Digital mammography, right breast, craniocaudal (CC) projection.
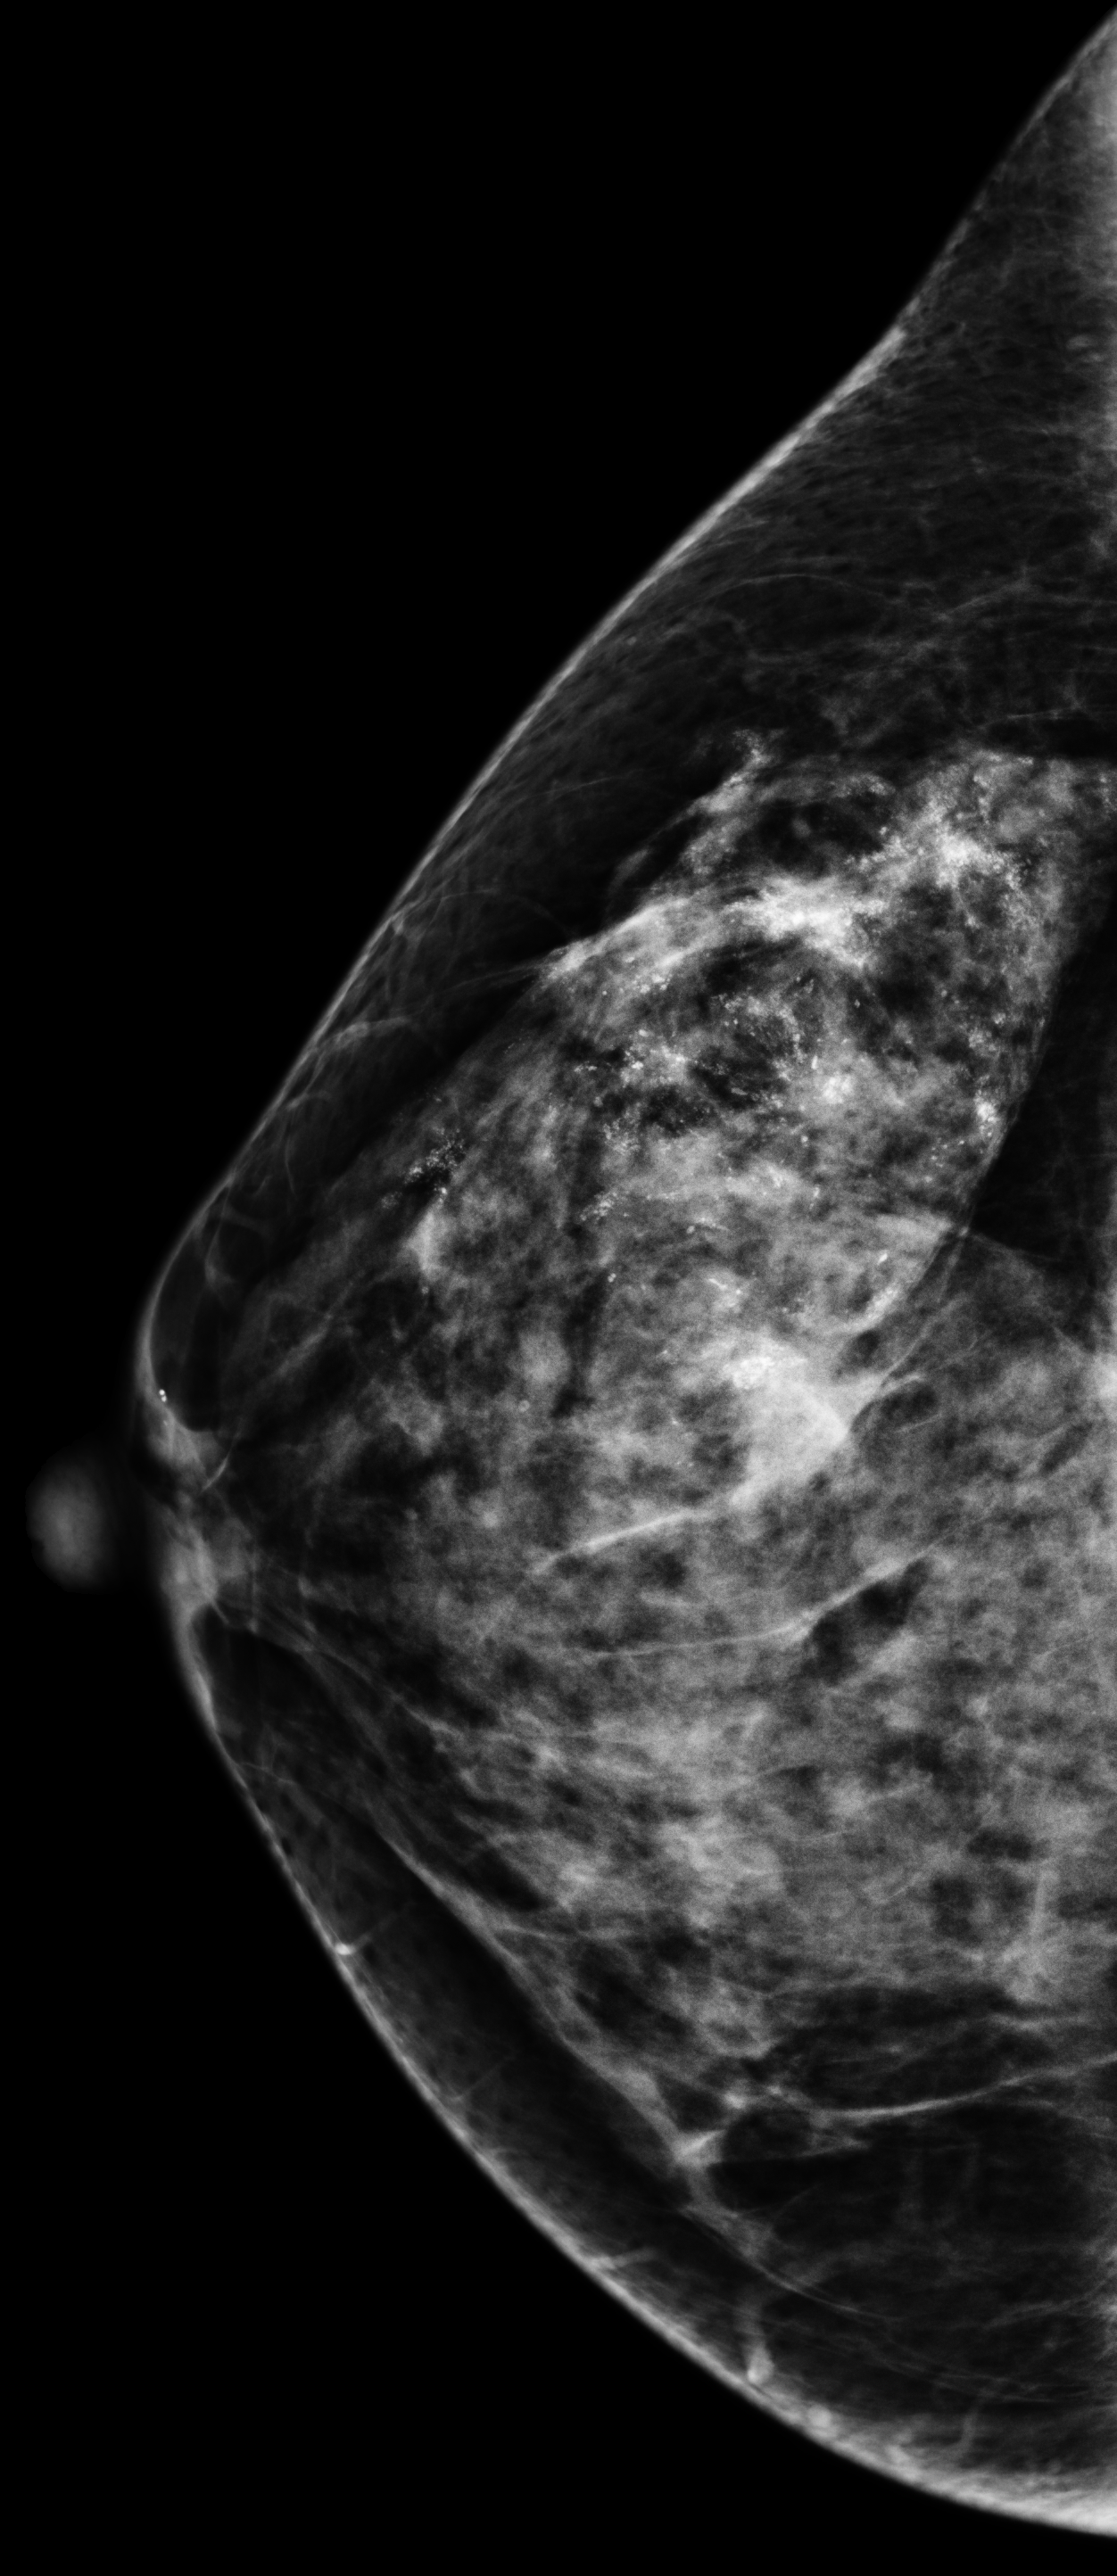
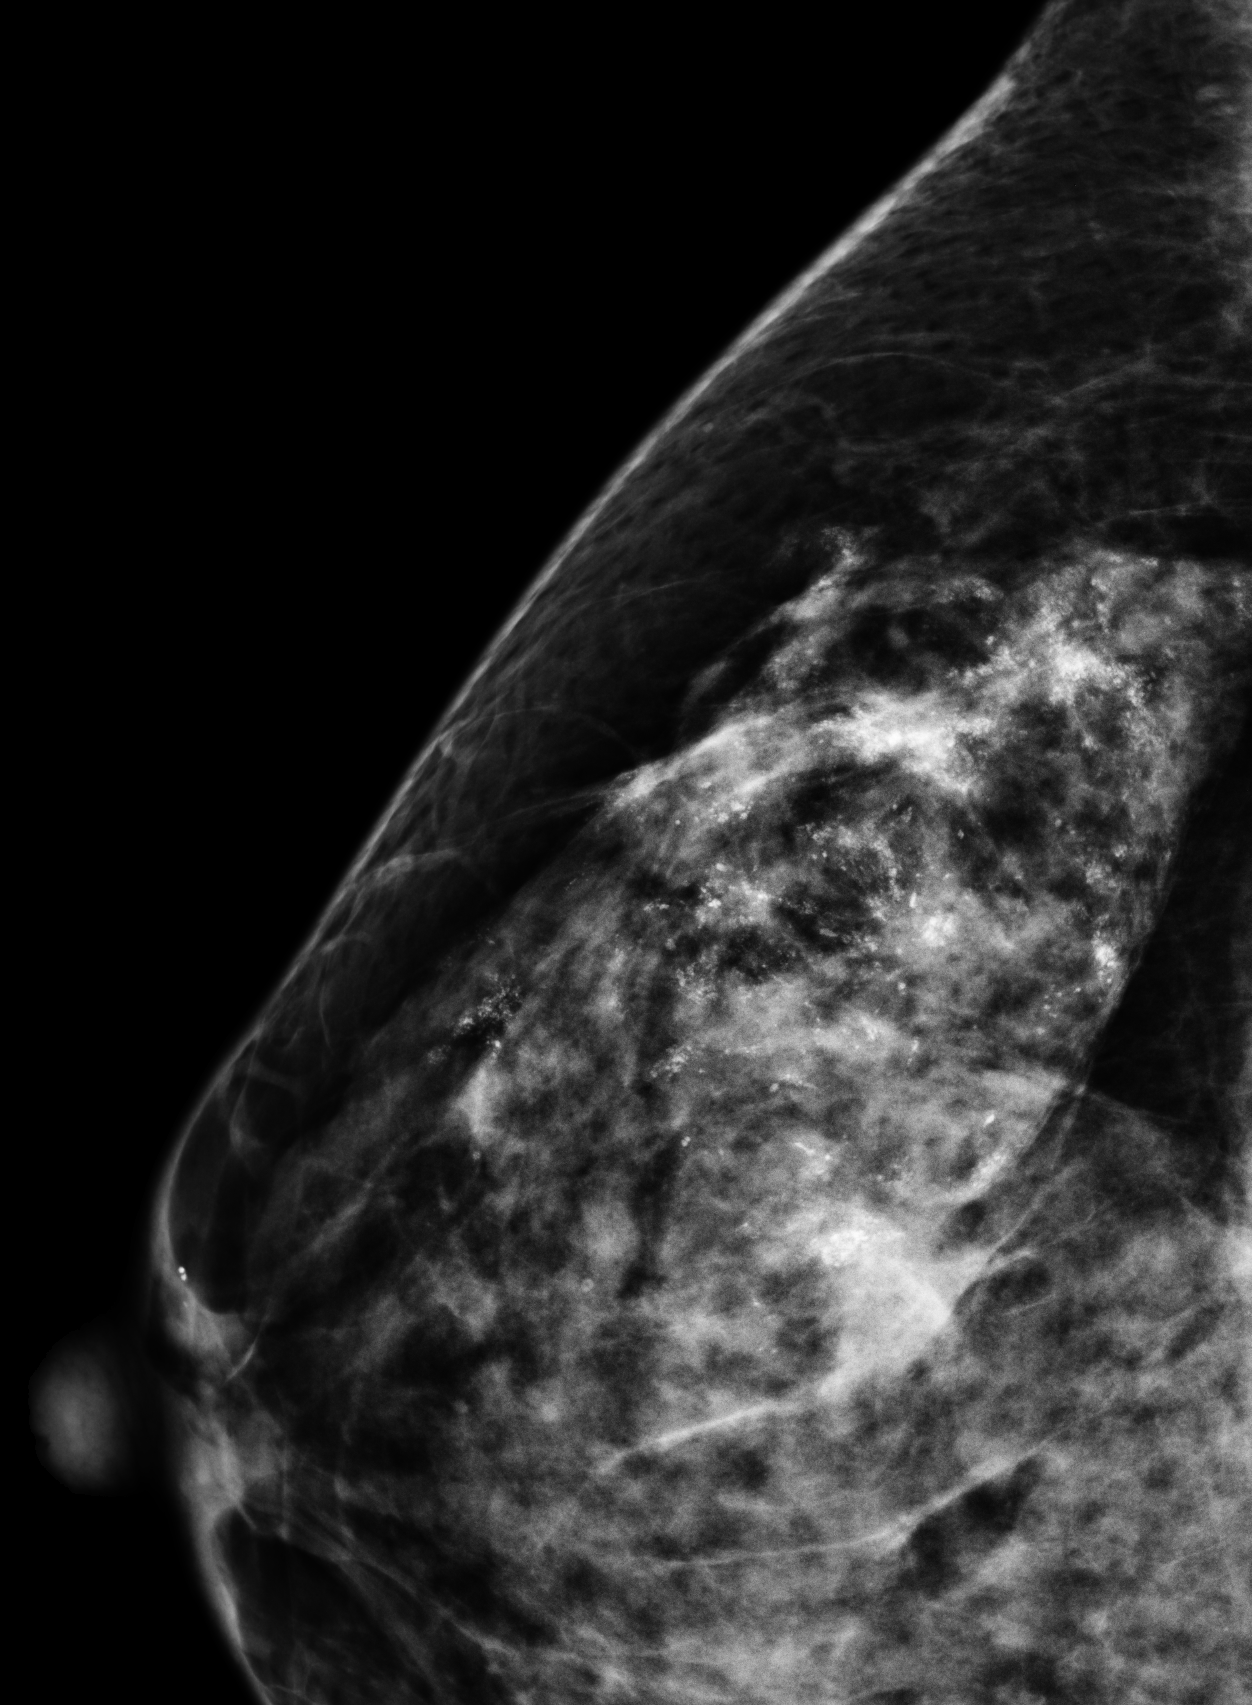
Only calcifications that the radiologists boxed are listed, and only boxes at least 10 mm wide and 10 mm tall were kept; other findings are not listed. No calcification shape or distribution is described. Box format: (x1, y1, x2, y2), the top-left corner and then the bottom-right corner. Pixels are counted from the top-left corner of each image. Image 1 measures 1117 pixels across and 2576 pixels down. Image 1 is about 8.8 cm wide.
Marked microcalcifications in image 1: (418, 728, 1117, 1493)
Box size (width x height): about 55 x 60 mm
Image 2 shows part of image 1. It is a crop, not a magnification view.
Marked microcalcifications in image 2: (469, 525, 1252, 1383)